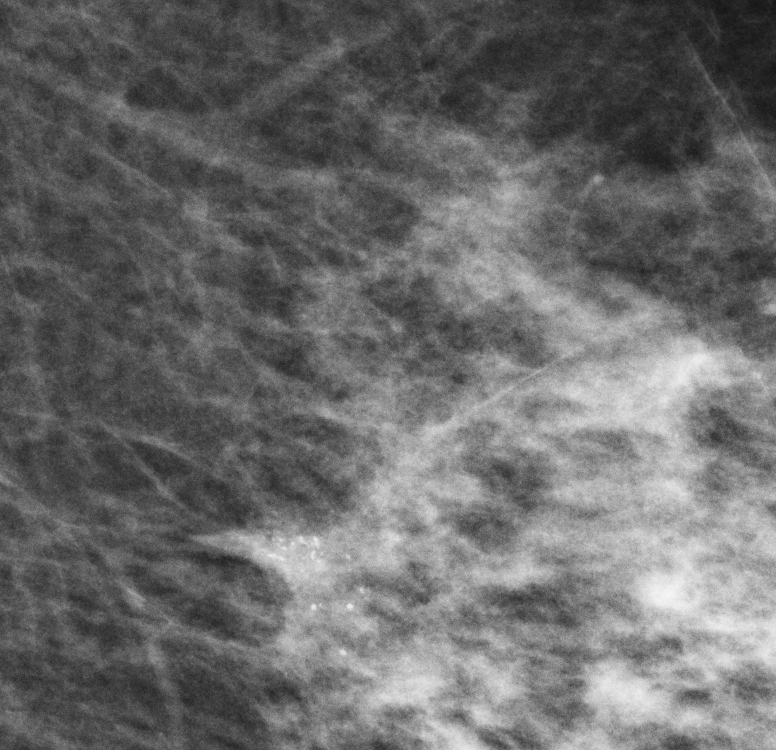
This image is cropped from a mammogram.
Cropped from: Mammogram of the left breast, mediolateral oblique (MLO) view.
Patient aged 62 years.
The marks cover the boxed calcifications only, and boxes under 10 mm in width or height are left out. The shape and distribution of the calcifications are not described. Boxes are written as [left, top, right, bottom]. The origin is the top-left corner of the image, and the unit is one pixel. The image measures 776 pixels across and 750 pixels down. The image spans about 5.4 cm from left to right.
Marked: microcalcifications, at [246, 482, 451, 702].
The box measures about 14 x 15 mm (width x height).